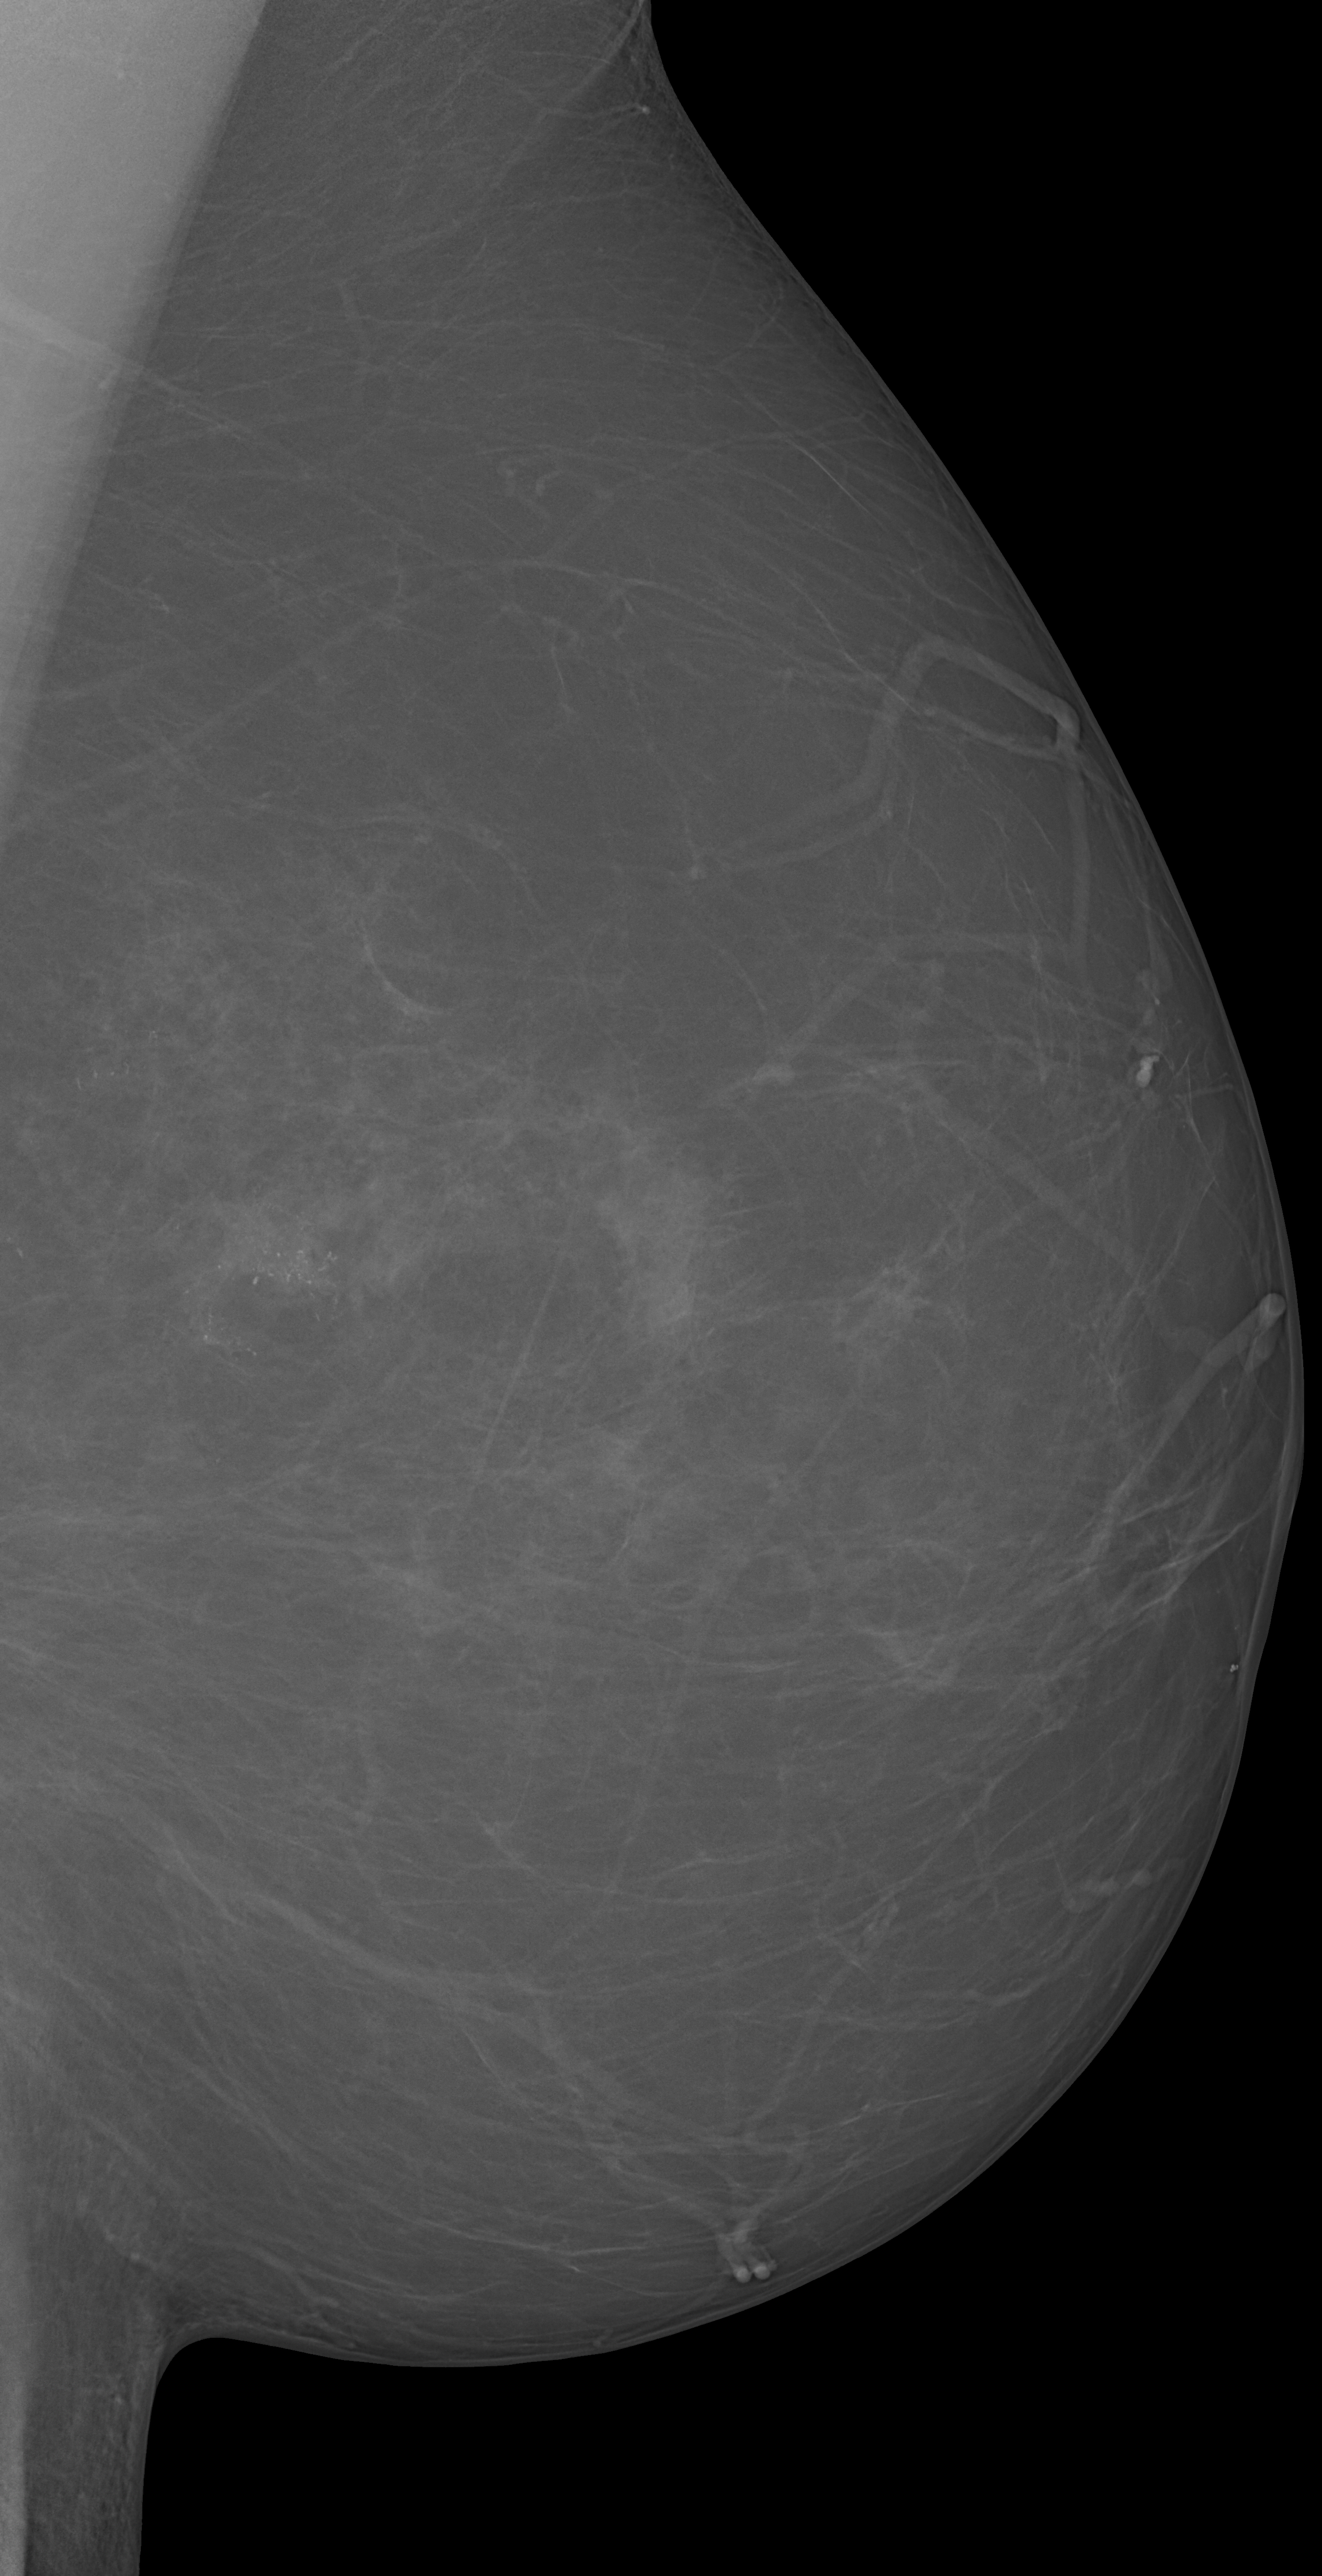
Mammogram of the left breast, MLO view.
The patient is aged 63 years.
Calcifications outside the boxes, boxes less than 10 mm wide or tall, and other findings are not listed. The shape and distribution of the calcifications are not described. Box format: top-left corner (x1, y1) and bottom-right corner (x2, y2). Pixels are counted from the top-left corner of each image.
The radiologists marked calcifications in image 1: {"x1": 168, "y1": 1204, "x2": 358, "y2": 1360}.
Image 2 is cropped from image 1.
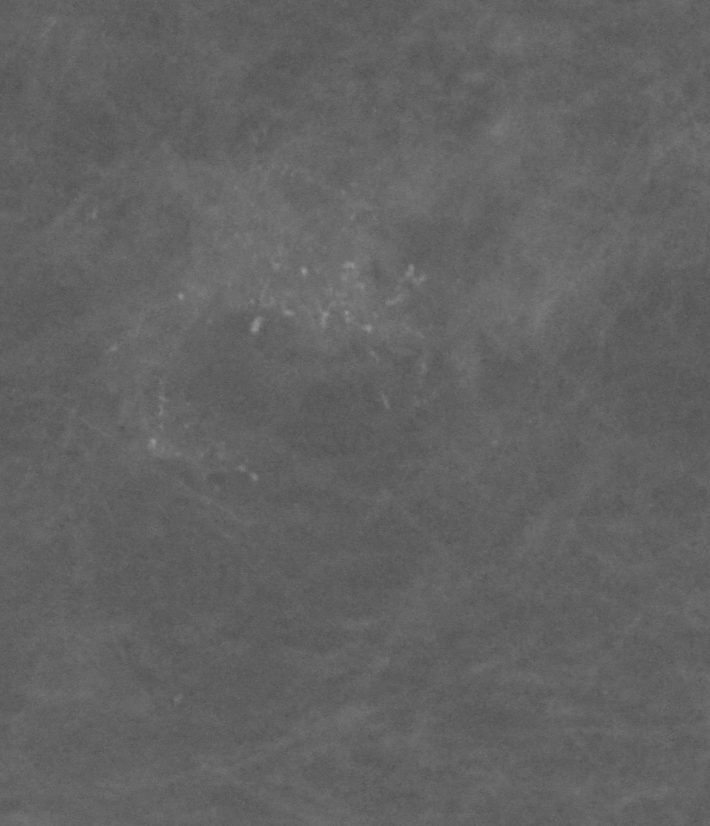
In image 2, the box around the marked calcifications lies at {"x1": 75, "y1": 166, "x2": 469, "y2": 491}.